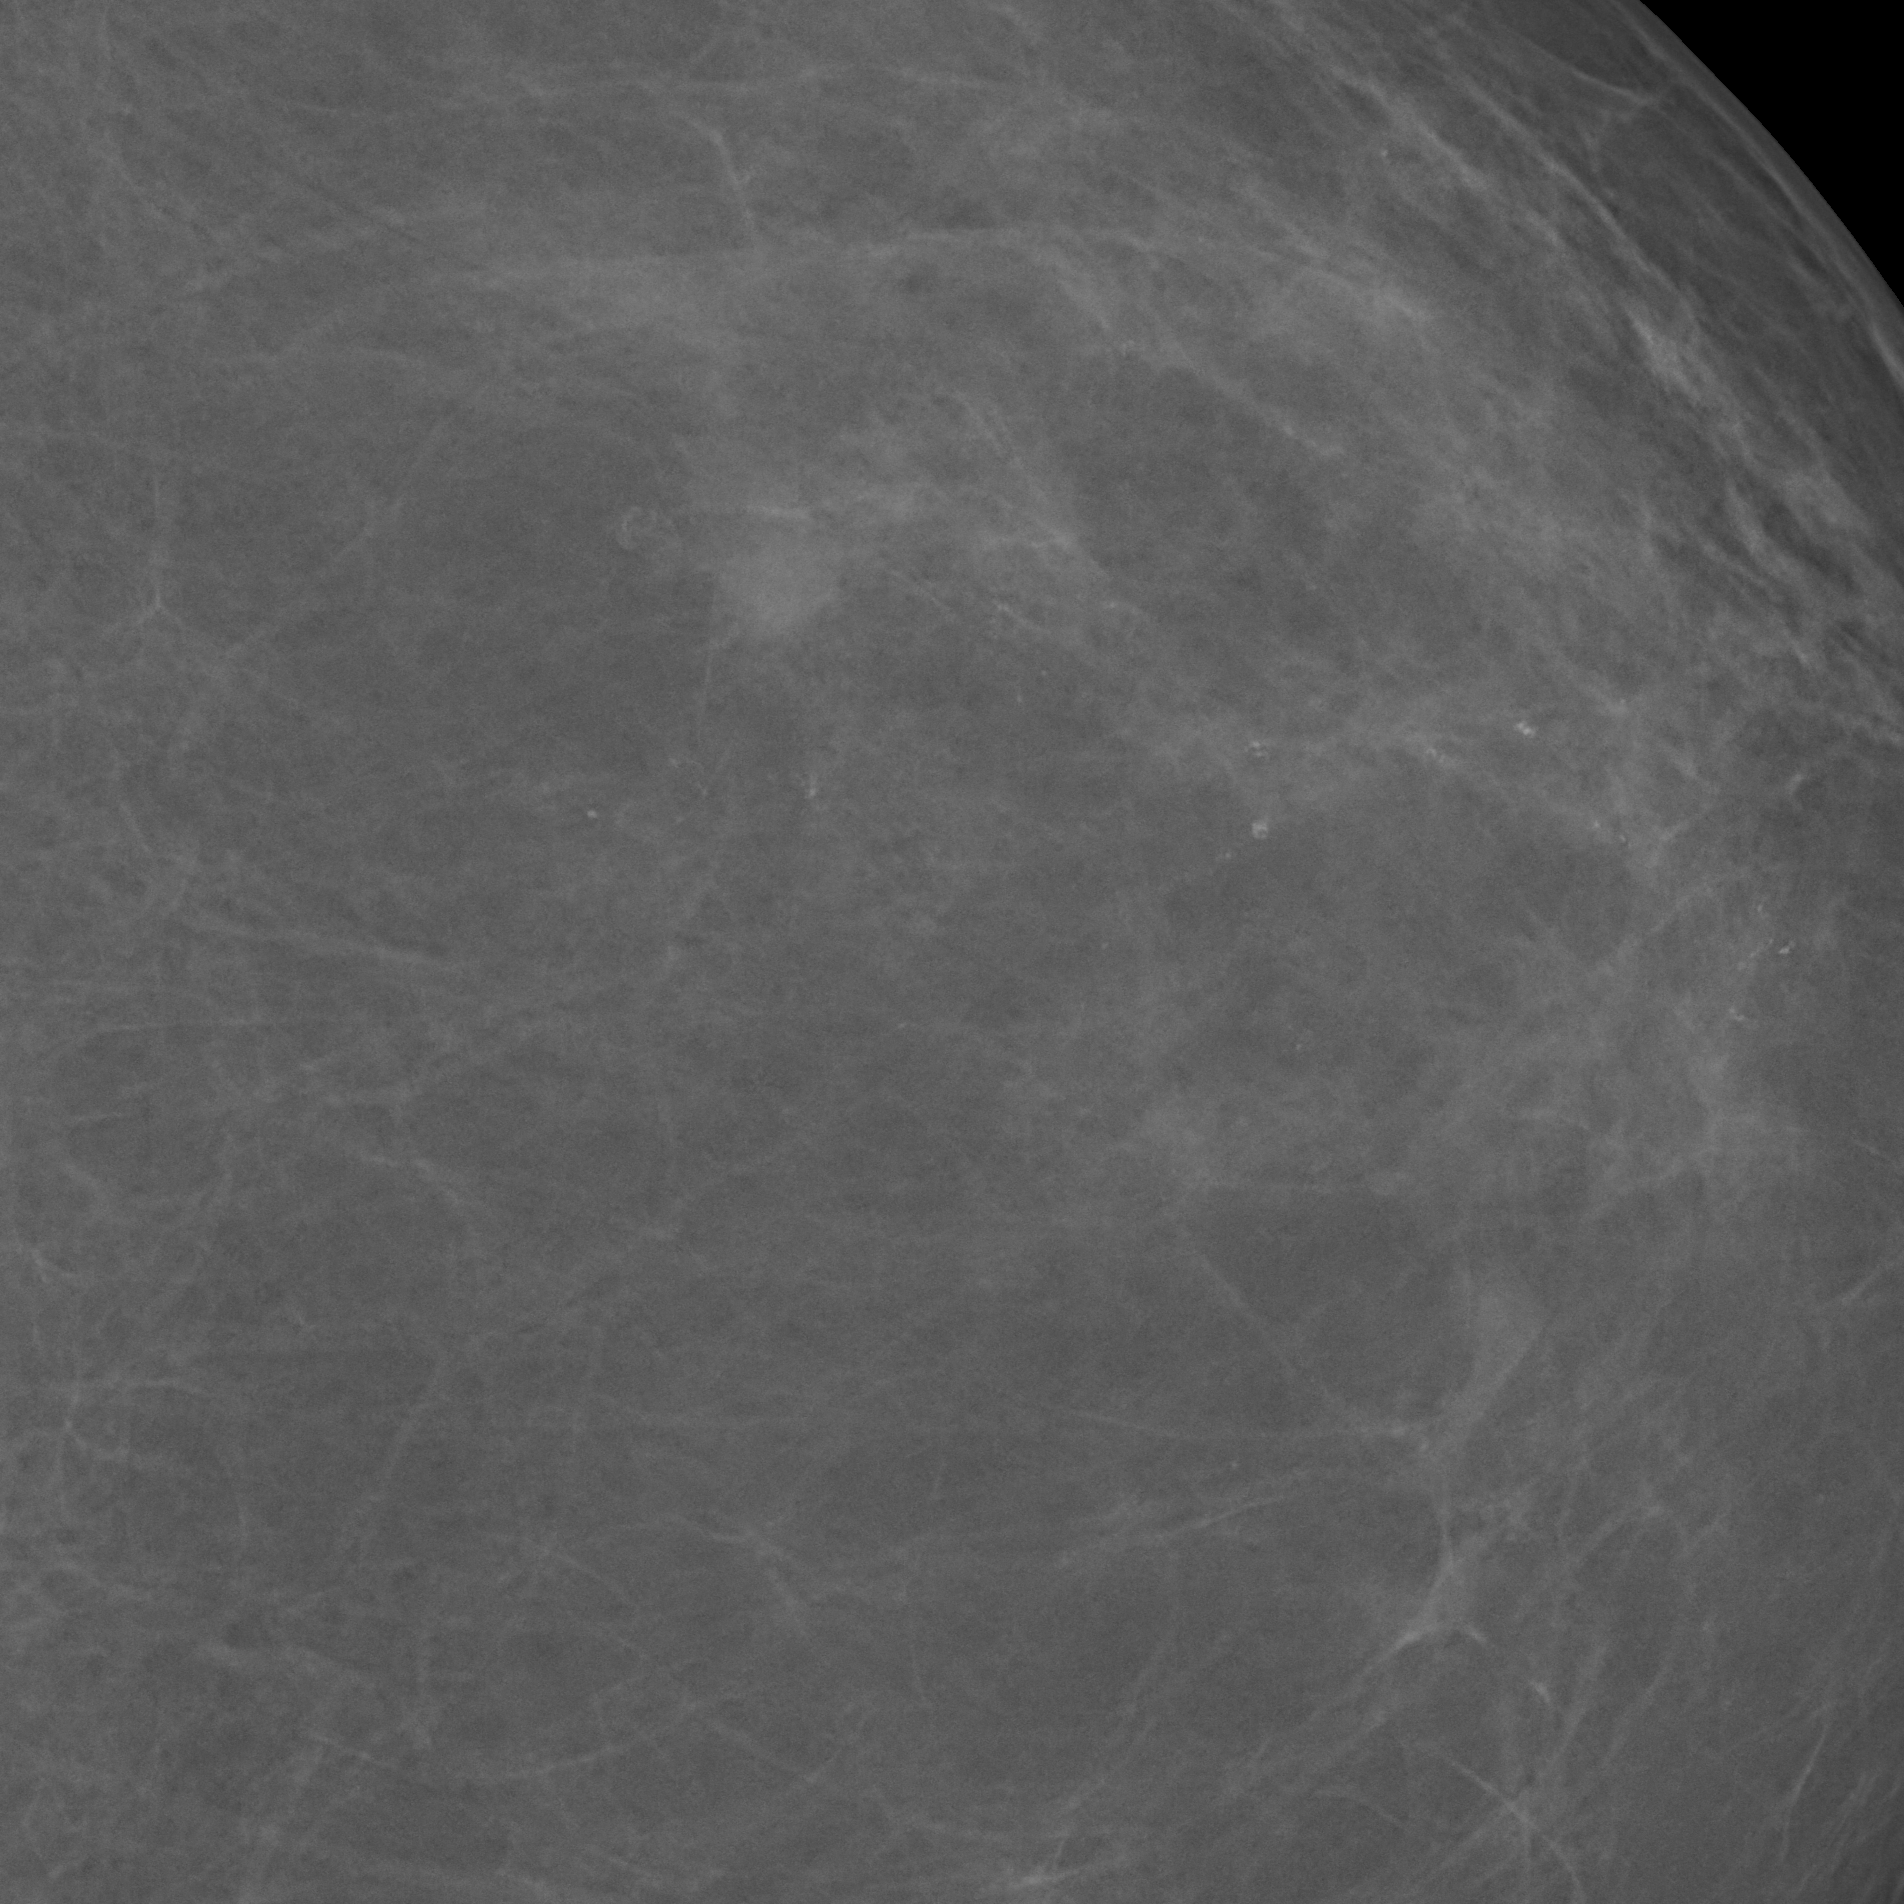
This image is cropped from a mammogram.
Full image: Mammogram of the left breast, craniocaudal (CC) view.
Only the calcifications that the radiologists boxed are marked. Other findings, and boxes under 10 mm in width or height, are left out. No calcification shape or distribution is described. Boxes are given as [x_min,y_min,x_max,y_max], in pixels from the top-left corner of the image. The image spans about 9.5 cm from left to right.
In the image, one box marks microcalcifications, at [566,699,1814,1014].
The box measures about 62 x 16 mm (width x height).